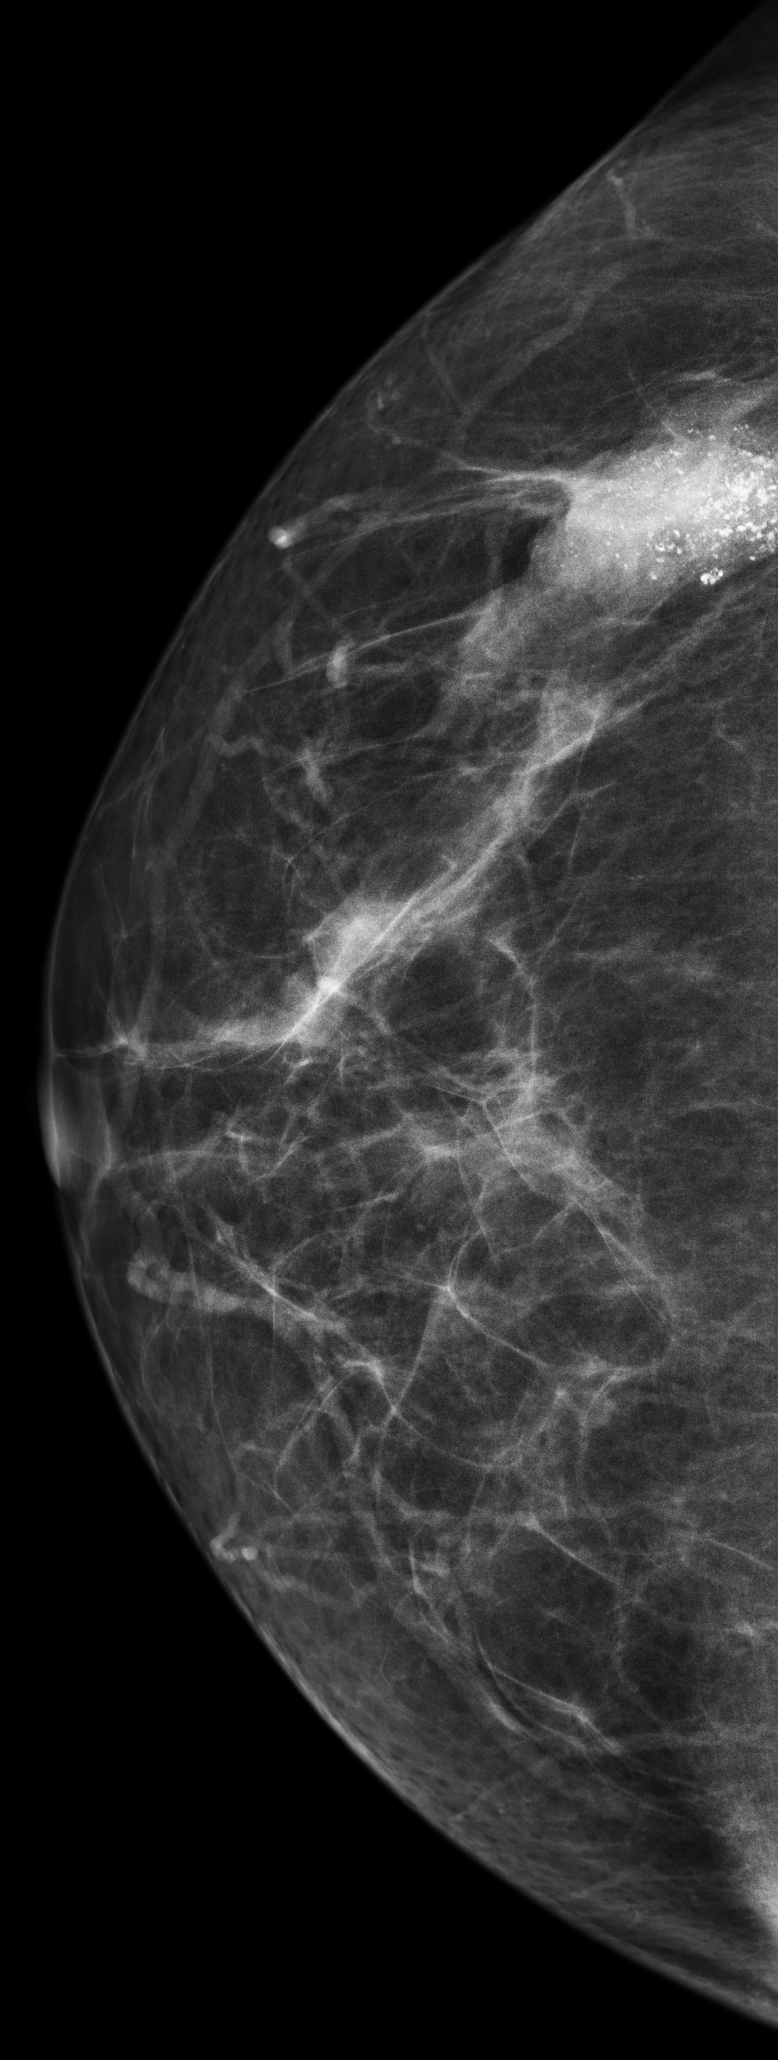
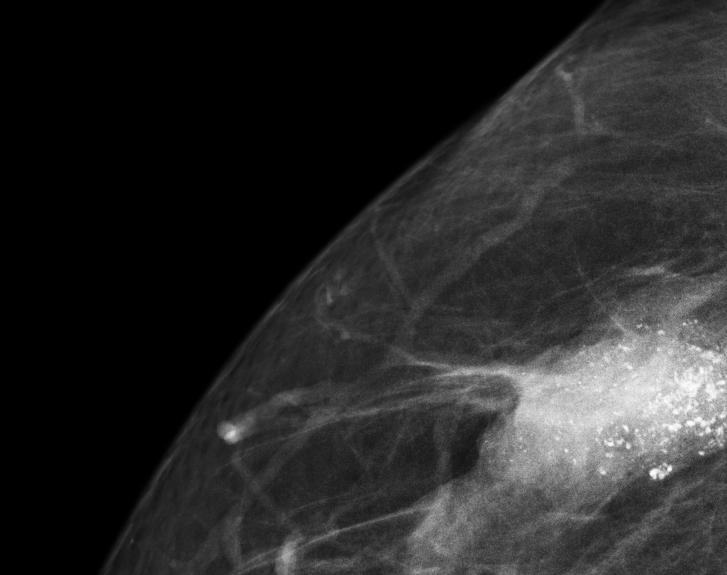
Examination: mammography. Right breast, CC view.
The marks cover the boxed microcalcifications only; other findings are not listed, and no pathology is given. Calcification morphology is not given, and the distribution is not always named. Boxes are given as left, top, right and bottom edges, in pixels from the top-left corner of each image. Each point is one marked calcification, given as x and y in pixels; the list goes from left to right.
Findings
Microcalcifications are marked in image 1 (one box): {"left": 517, "top": 401, "right": 776, "bottom": 600}.
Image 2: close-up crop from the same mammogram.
In image 2, the box around the marked calcifications lies at {"left": 466, "top": 296, "right": 725, "bottom": 495}.
64 individual microcalcifications are marked in image 2: {"x": 511, "y": 460}, {"x": 520, "y": 438}, {"x": 520, "y": 447}, {"x": 523, "y": 373}, {"x": 525, "y": 451}, {"x": 557, "y": 438}, {"x": 558, "y": 384}, {"x": 566, "y": 450}, {"x": 571, "y": 421}, {"x": 574, "y": 460}, {"x": 579, "y": 382}, {"x": 592, "y": 364}, {"x": 596, "y": 439}, {"x": 600, "y": 429}, {"x": 601, "y": 365}, {"x": 603, "y": 472}, {"x": 608, "y": 455}, {"x": 610, "y": 444}, {"x": 611, "y": 422}, {"x": 613, "y": 393}, {"x": 615, "y": 384}, {"x": 615, "y": 413}, {"x": 619, "y": 442}, {"x": 625, "y": 348}, {"x": 625, "y": 427}, {"x": 628, "y": 446}, {"x": 629, "y": 367}, {"x": 633, "y": 376}, {"x": 636, "y": 430}, {"x": 638, "y": 326}, {"x": 650, "y": 403}, {"x": 653, "y": 435}, {"x": 653, "y": 472}, {"x": 658, "y": 349}, {"x": 660, "y": 332}, {"x": 662, "y": 475}, {"x": 663, "y": 425}, {"x": 665, "y": 451}, {"x": 665, "y": 464}, {"x": 666, "y": 401}, {"x": 669, "y": 469}, {"x": 671, "y": 427}, {"x": 675, "y": 411}, {"x": 676, "y": 379}, {"x": 677, "y": 392}, {"x": 678, "y": 425}, {"x": 684, "y": 324}, {"x": 689, "y": 423}, {"x": 690, "y": 388}, {"x": 695, "y": 321}, {"x": 695, "y": 377}, {"x": 696, "y": 403}, {"x": 697, "y": 349}, {"x": 699, "y": 419}, {"x": 700, "y": 434}, {"x": 701, "y": 371}, {"x": 701, "y": 453}, {"x": 703, "y": 423}, {"x": 708, "y": 430}, {"x": 710, "y": 391}, {"x": 711, "y": 368}, {"x": 713, "y": 419}, {"x": 717, "y": 347}, {"x": 717, "y": 360}.